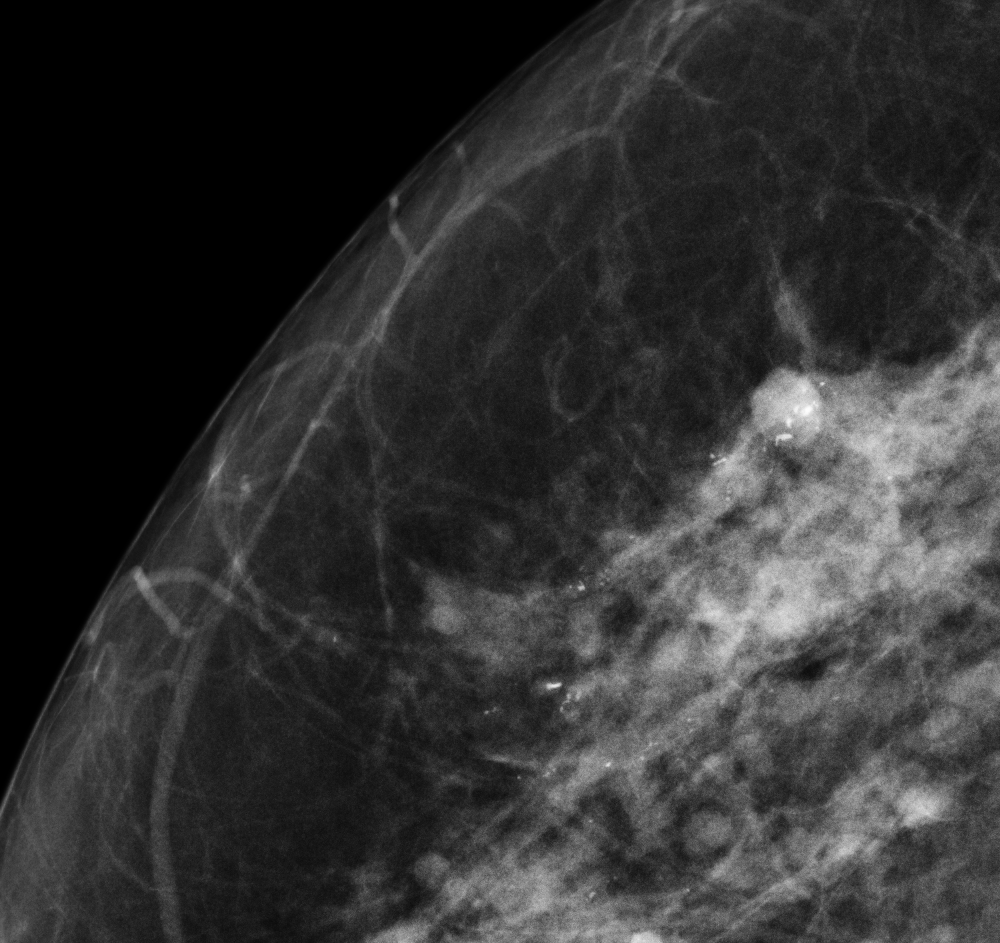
Close-up crop from a mammogram.
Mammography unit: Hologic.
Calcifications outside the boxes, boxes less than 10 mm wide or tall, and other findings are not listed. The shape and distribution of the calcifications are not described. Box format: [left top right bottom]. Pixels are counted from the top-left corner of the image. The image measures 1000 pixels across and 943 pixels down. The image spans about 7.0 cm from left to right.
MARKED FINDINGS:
The radiologists marked microcalcifications: [463 633 748 910] and [654 346 876 529].
Size of the boxes: about 20 x 19 mm and 16 x 13 mm (width x height).